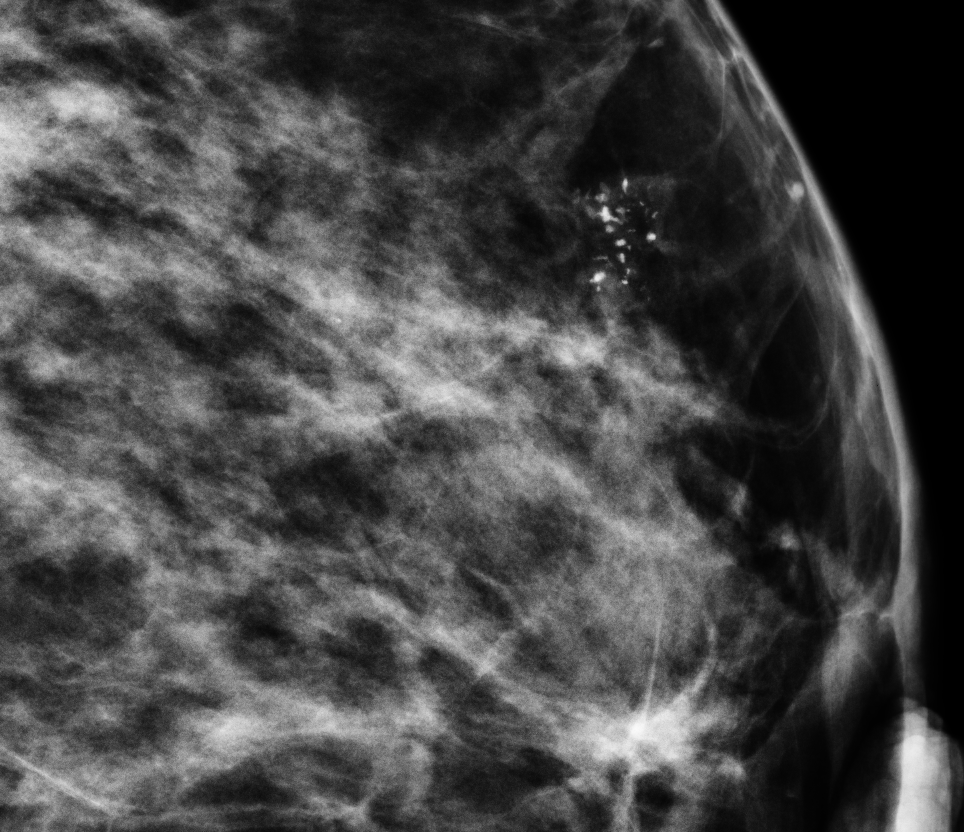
Close-up crop from a mammogram.
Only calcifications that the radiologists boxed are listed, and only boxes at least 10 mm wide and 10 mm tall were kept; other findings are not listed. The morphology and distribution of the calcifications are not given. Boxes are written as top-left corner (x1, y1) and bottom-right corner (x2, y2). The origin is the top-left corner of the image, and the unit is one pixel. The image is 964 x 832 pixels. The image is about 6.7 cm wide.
{"finding": "microcalcifications", "boxes": [{"x1": 533, "y1": 160, "x2": 699, "y2": 326}], "box_sizes": ["12 x 12 mm"]}